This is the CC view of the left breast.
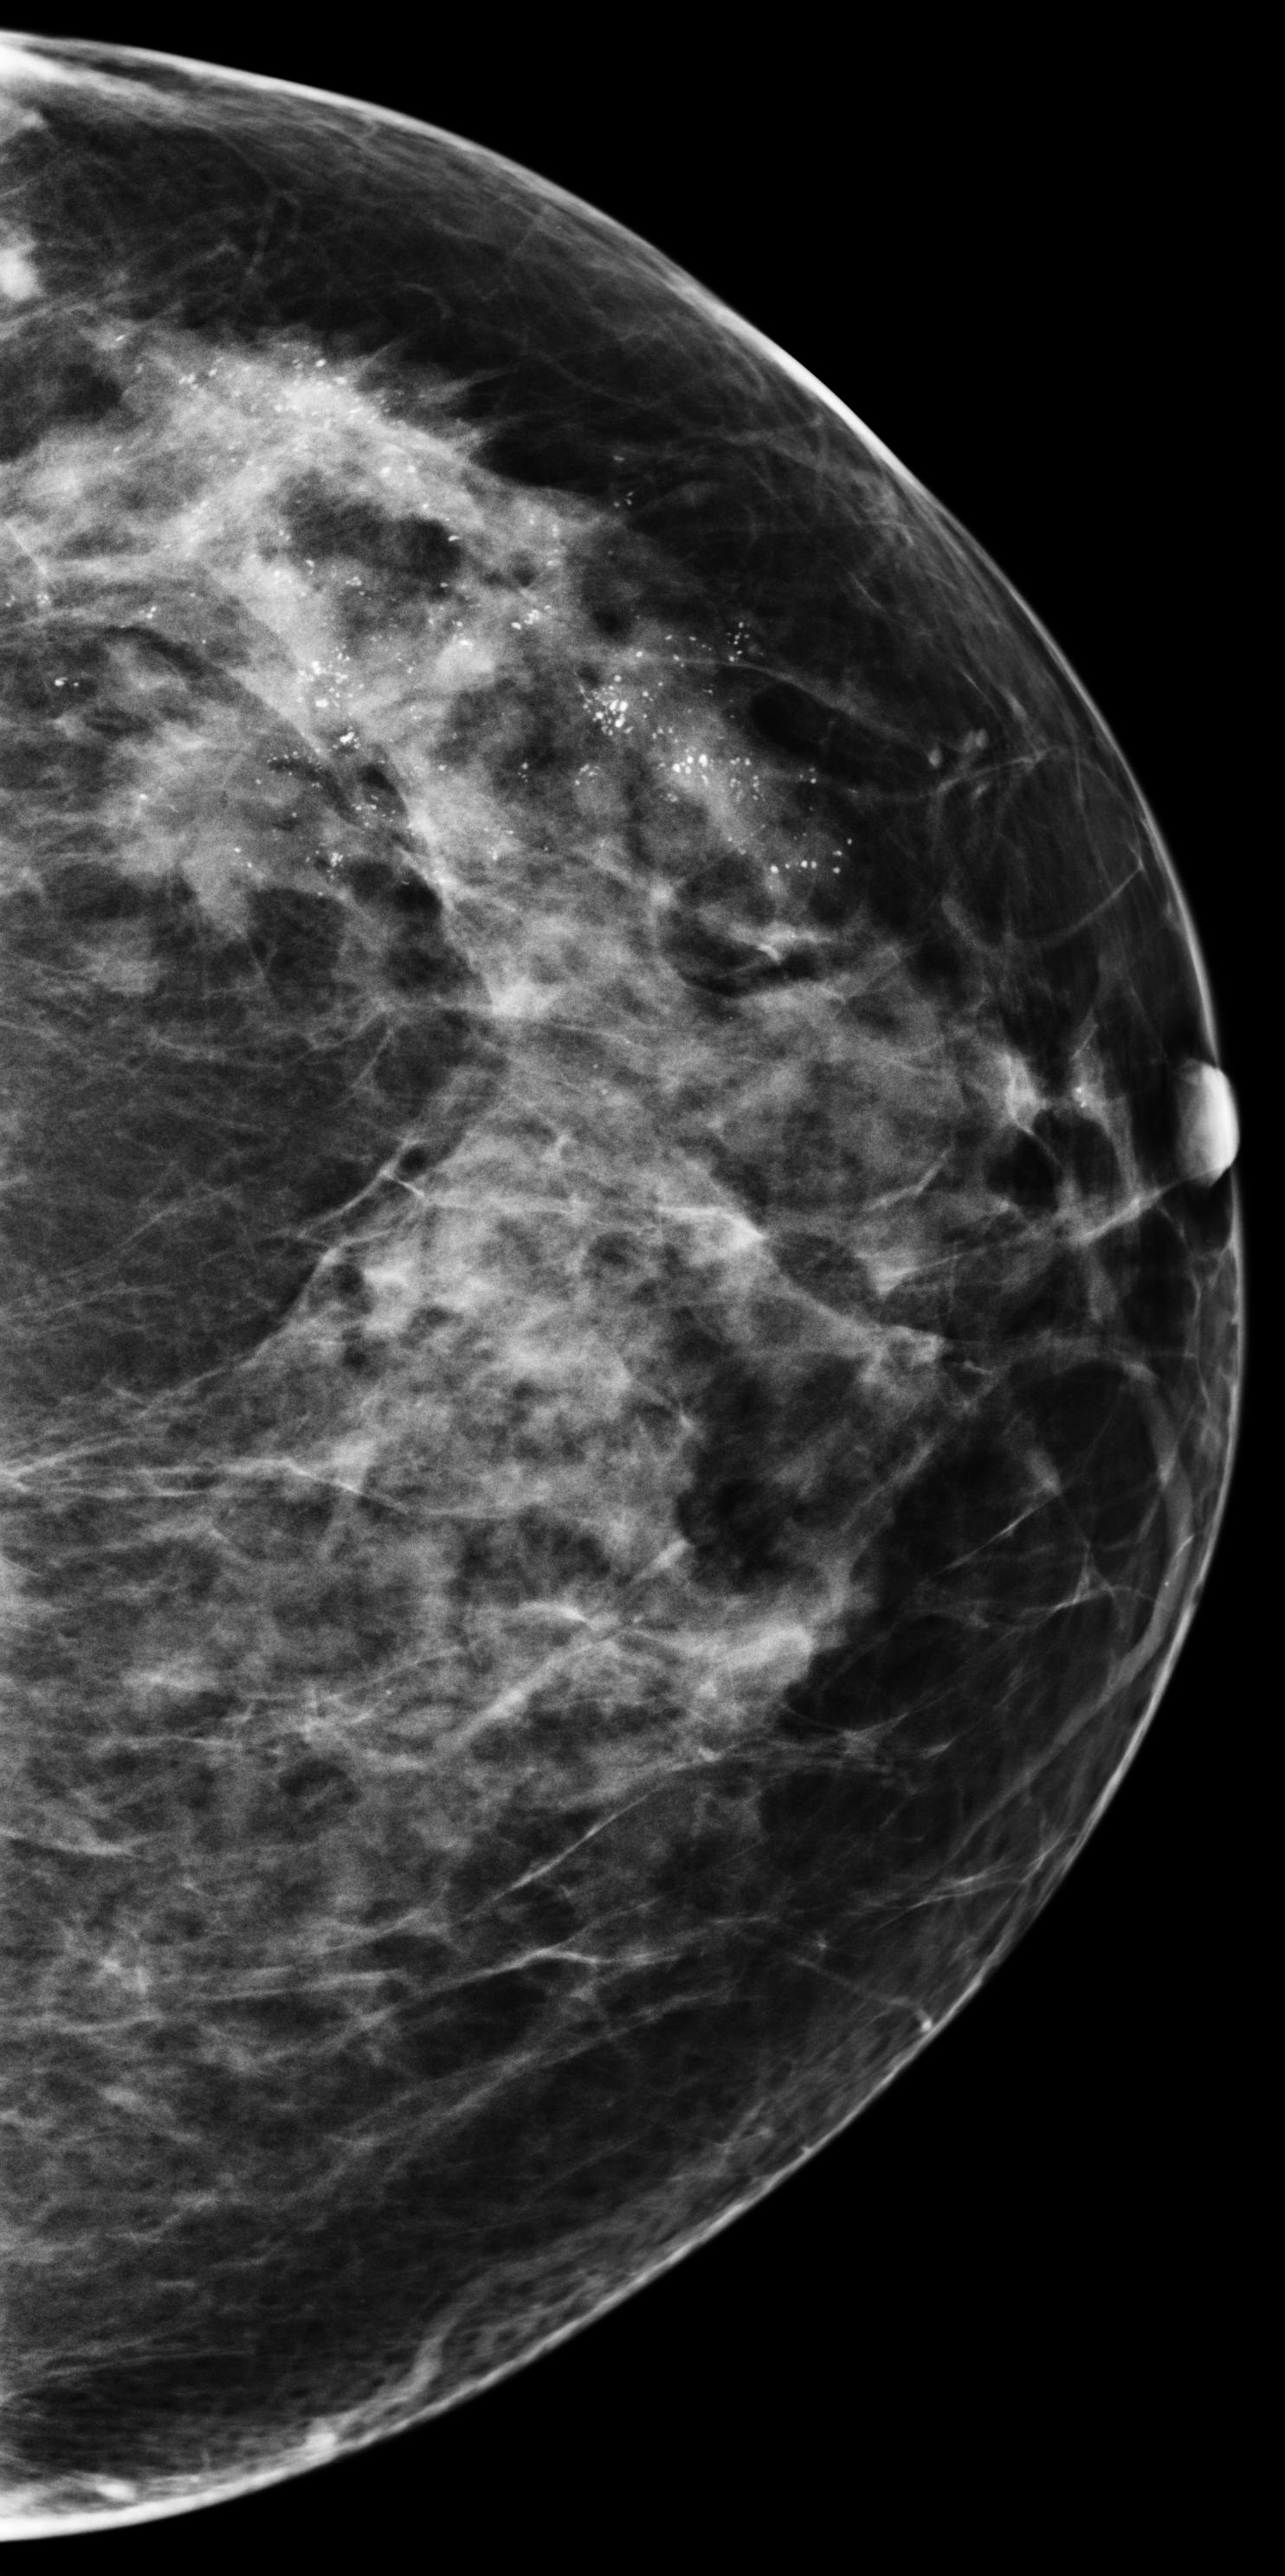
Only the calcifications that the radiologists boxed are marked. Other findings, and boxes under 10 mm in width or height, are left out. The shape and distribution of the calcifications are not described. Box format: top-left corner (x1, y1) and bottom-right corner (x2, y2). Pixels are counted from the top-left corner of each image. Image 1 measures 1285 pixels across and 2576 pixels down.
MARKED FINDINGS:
Calcifications are marked in image 1 (one box): (x1=11, y1=239, x2=862, y2=1168).
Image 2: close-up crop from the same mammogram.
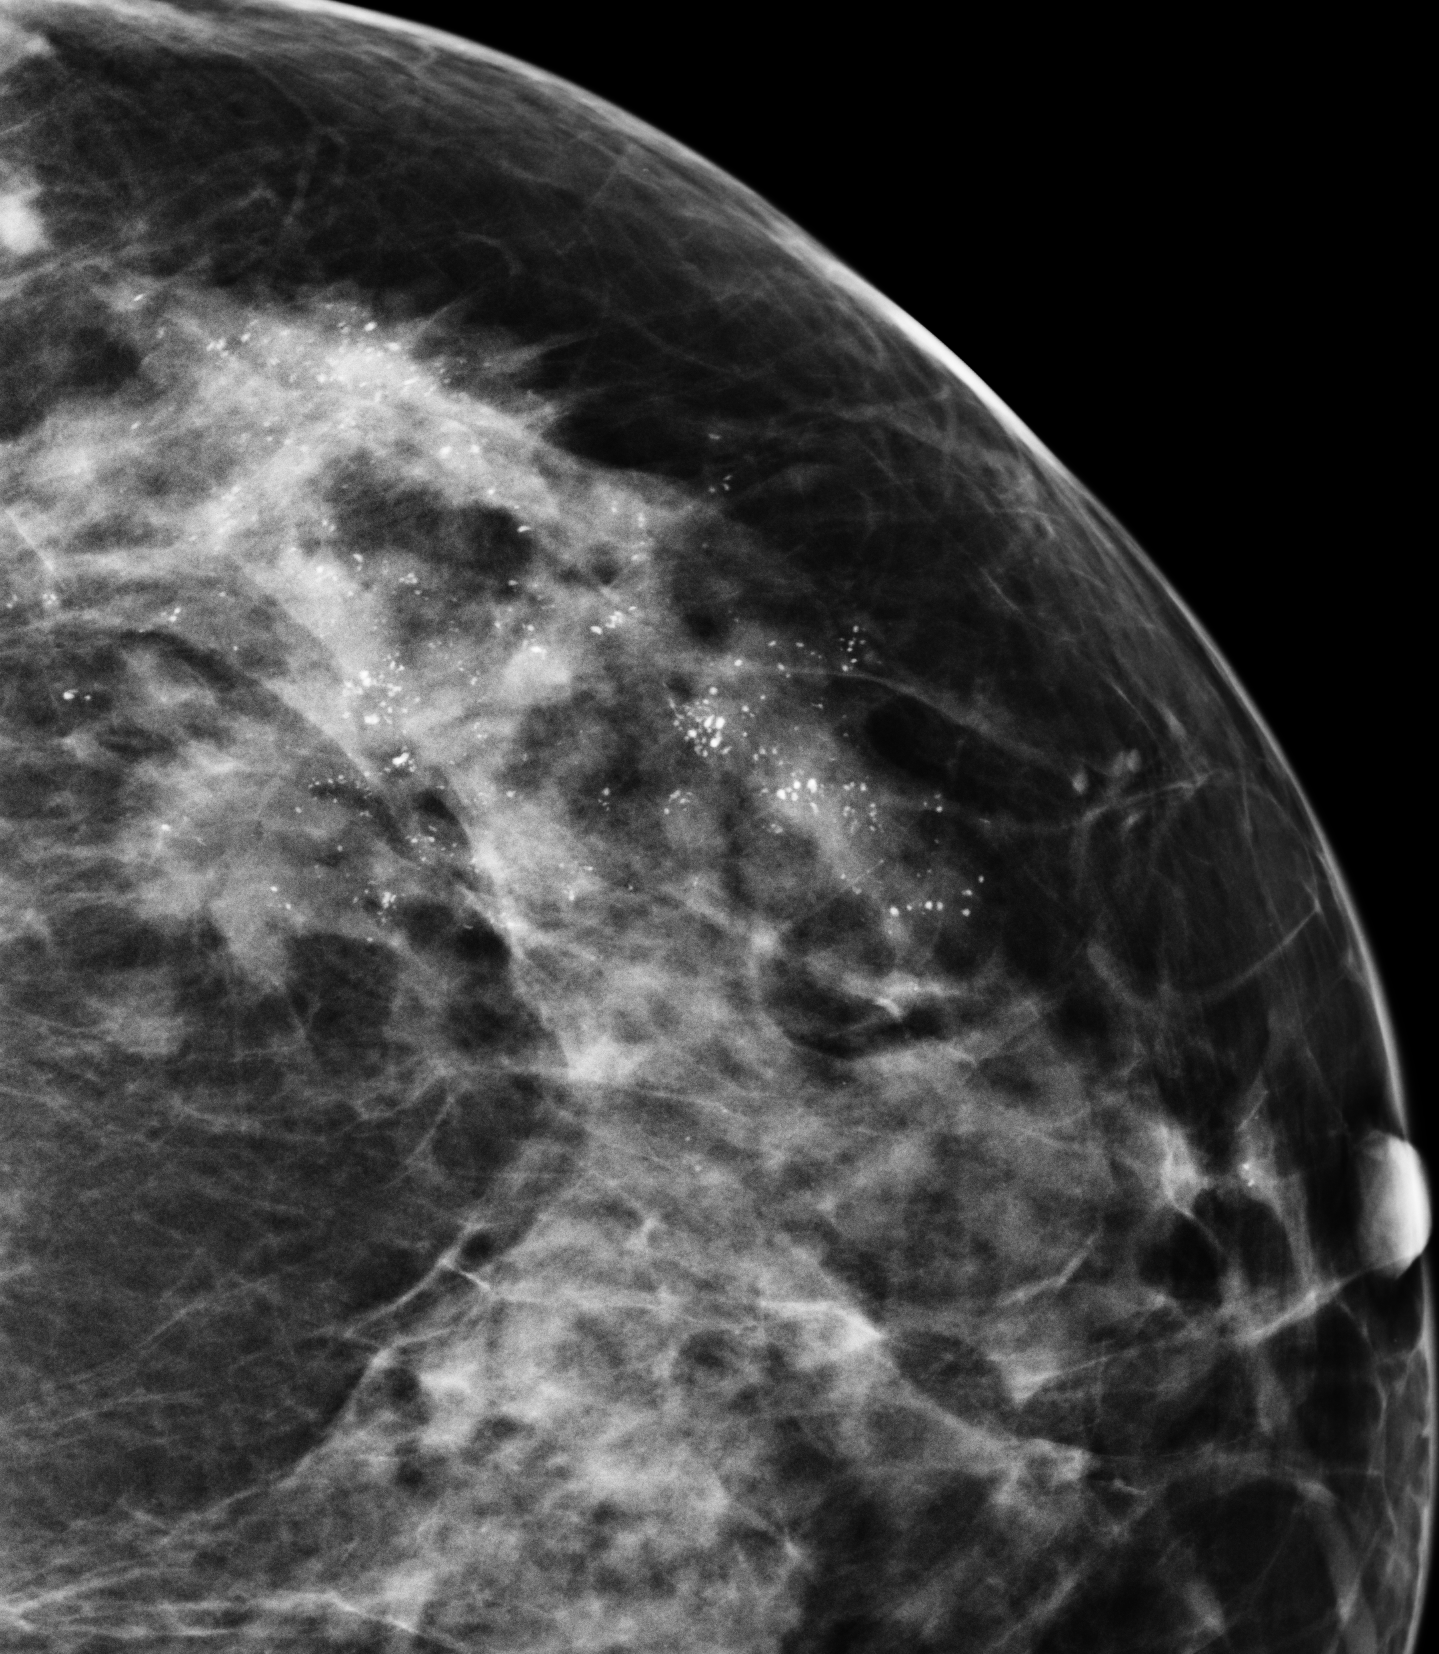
Within this crop (image 2) the box around the marked calcifications lies at (x1=13, y1=183, x2=995, y2=1256).